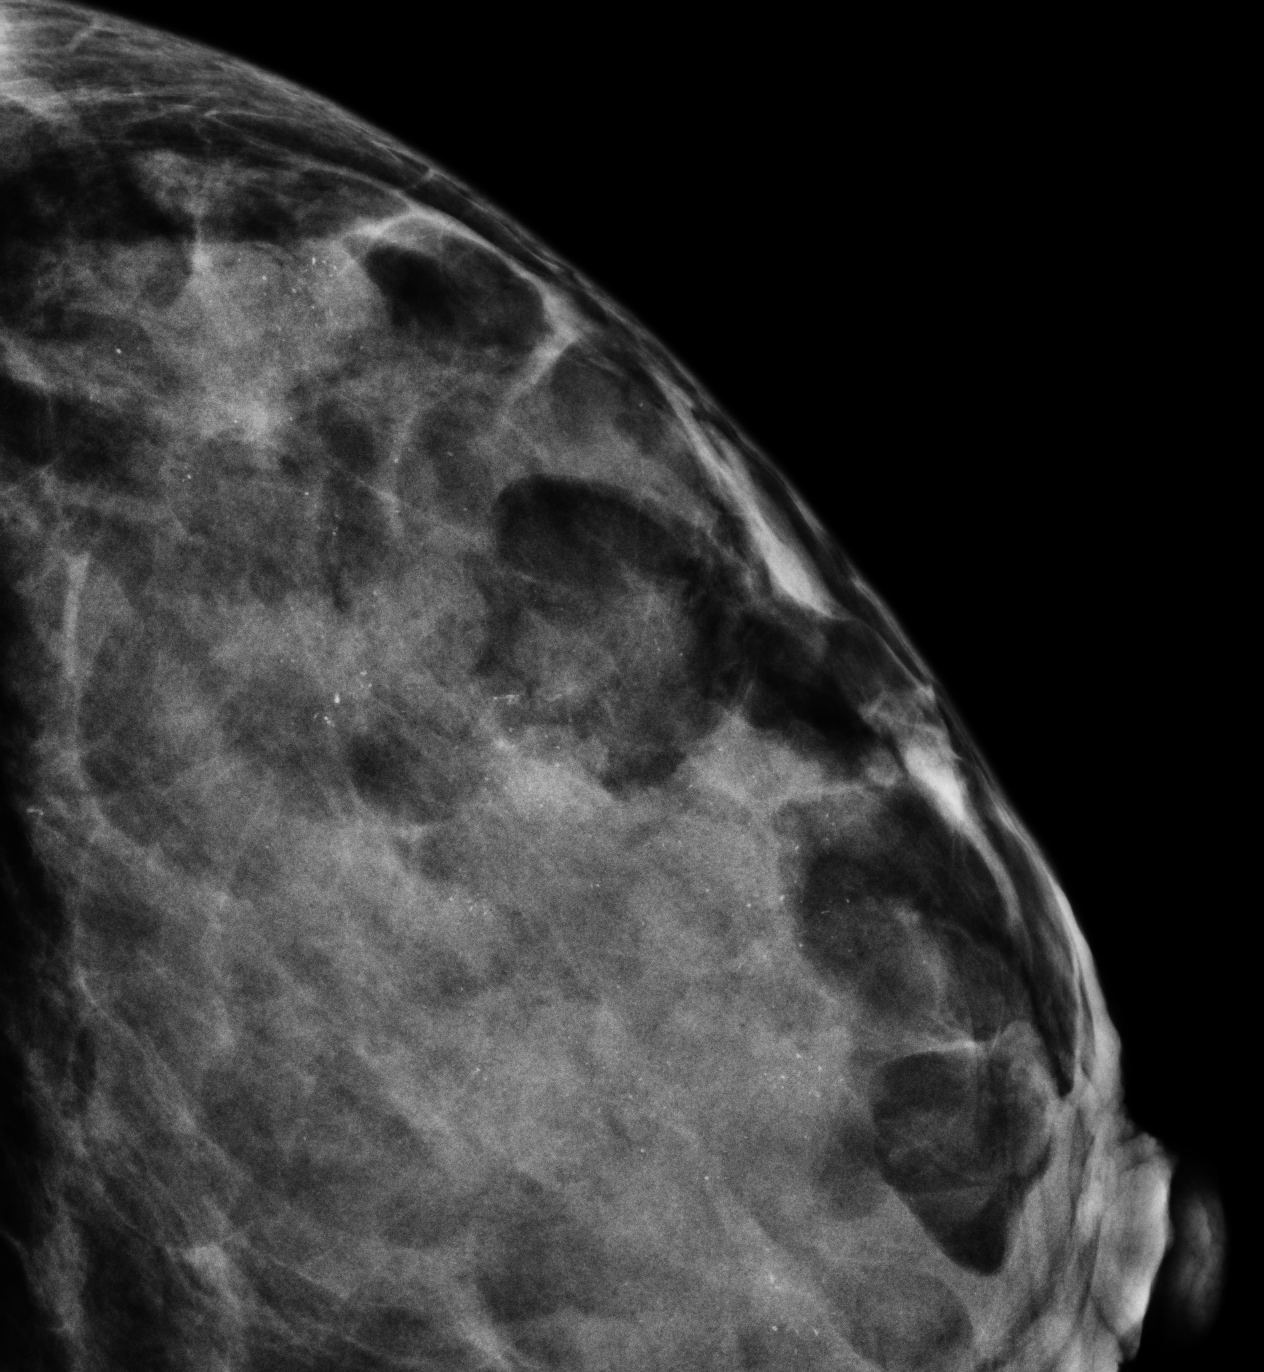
This image is cropped from a mammogram.
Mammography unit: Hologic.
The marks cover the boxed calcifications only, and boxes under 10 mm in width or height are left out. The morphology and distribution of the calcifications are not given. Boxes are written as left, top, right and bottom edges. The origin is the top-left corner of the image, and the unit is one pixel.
Marked microcalcifications: (left=152, top=186, right=398, bottom=471); (left=677, top=778, right=897, bottom=1222)